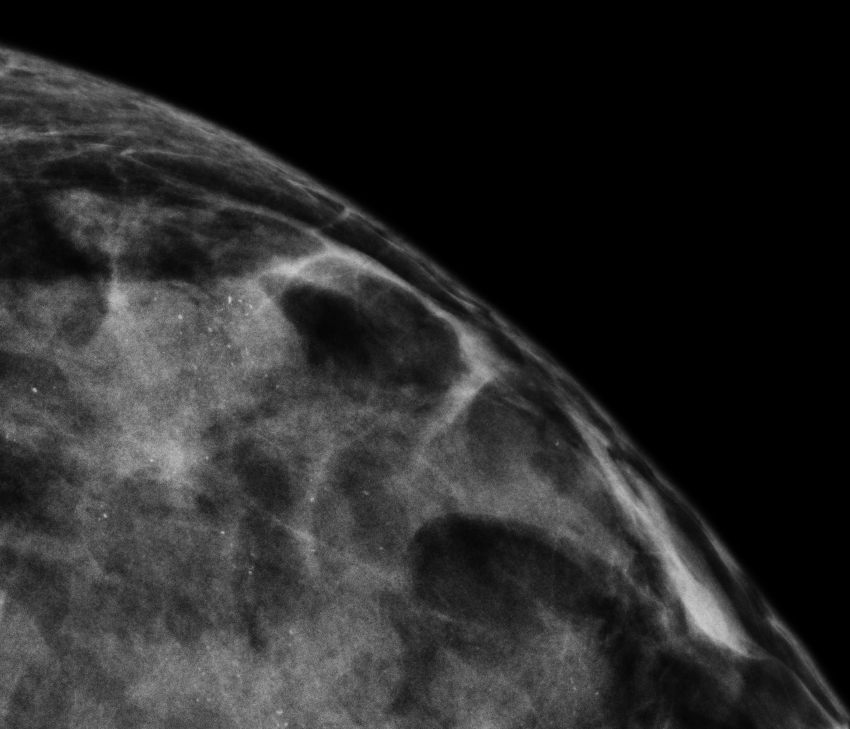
Cropped detail of a digital mammogram.
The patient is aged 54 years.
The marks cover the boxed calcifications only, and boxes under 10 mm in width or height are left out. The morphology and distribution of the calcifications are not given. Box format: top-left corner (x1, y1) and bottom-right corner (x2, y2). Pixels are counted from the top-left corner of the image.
{"finding": "calcifications", "boxes": [{"x1": 68, "y1": 225, "x2": 314, "y2": 510}]}